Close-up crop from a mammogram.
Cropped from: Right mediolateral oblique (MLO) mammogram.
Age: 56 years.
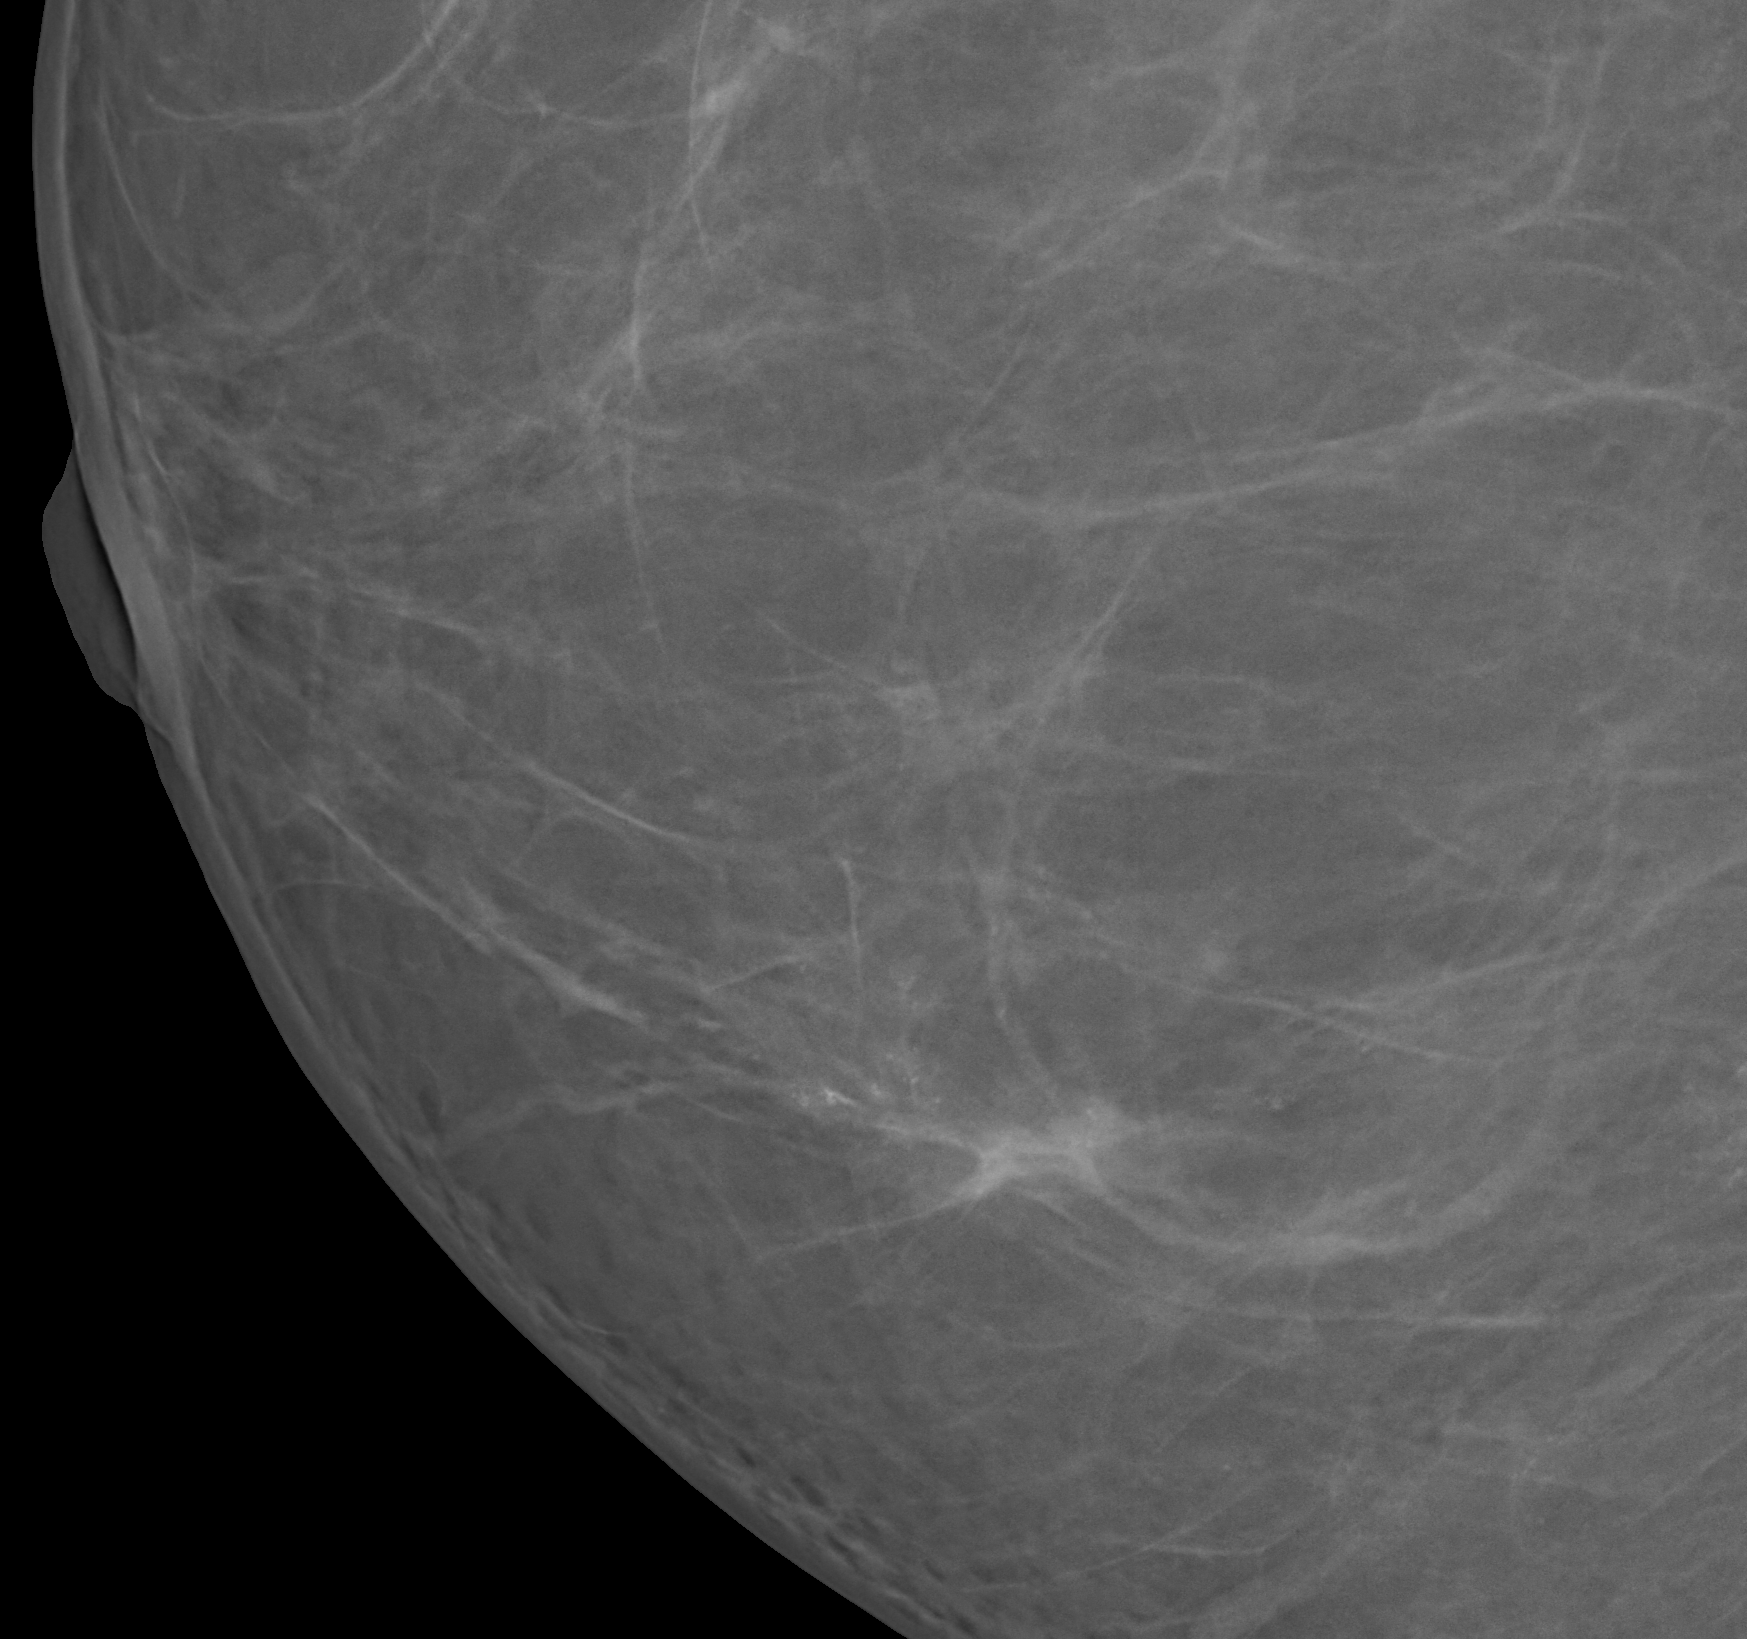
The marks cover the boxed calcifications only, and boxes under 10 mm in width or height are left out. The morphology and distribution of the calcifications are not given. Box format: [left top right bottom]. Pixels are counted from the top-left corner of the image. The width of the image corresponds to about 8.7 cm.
The radiologists marked calcifications: [746 928 1260 1228].
The box measures about 26 x 15 mm (width x height).